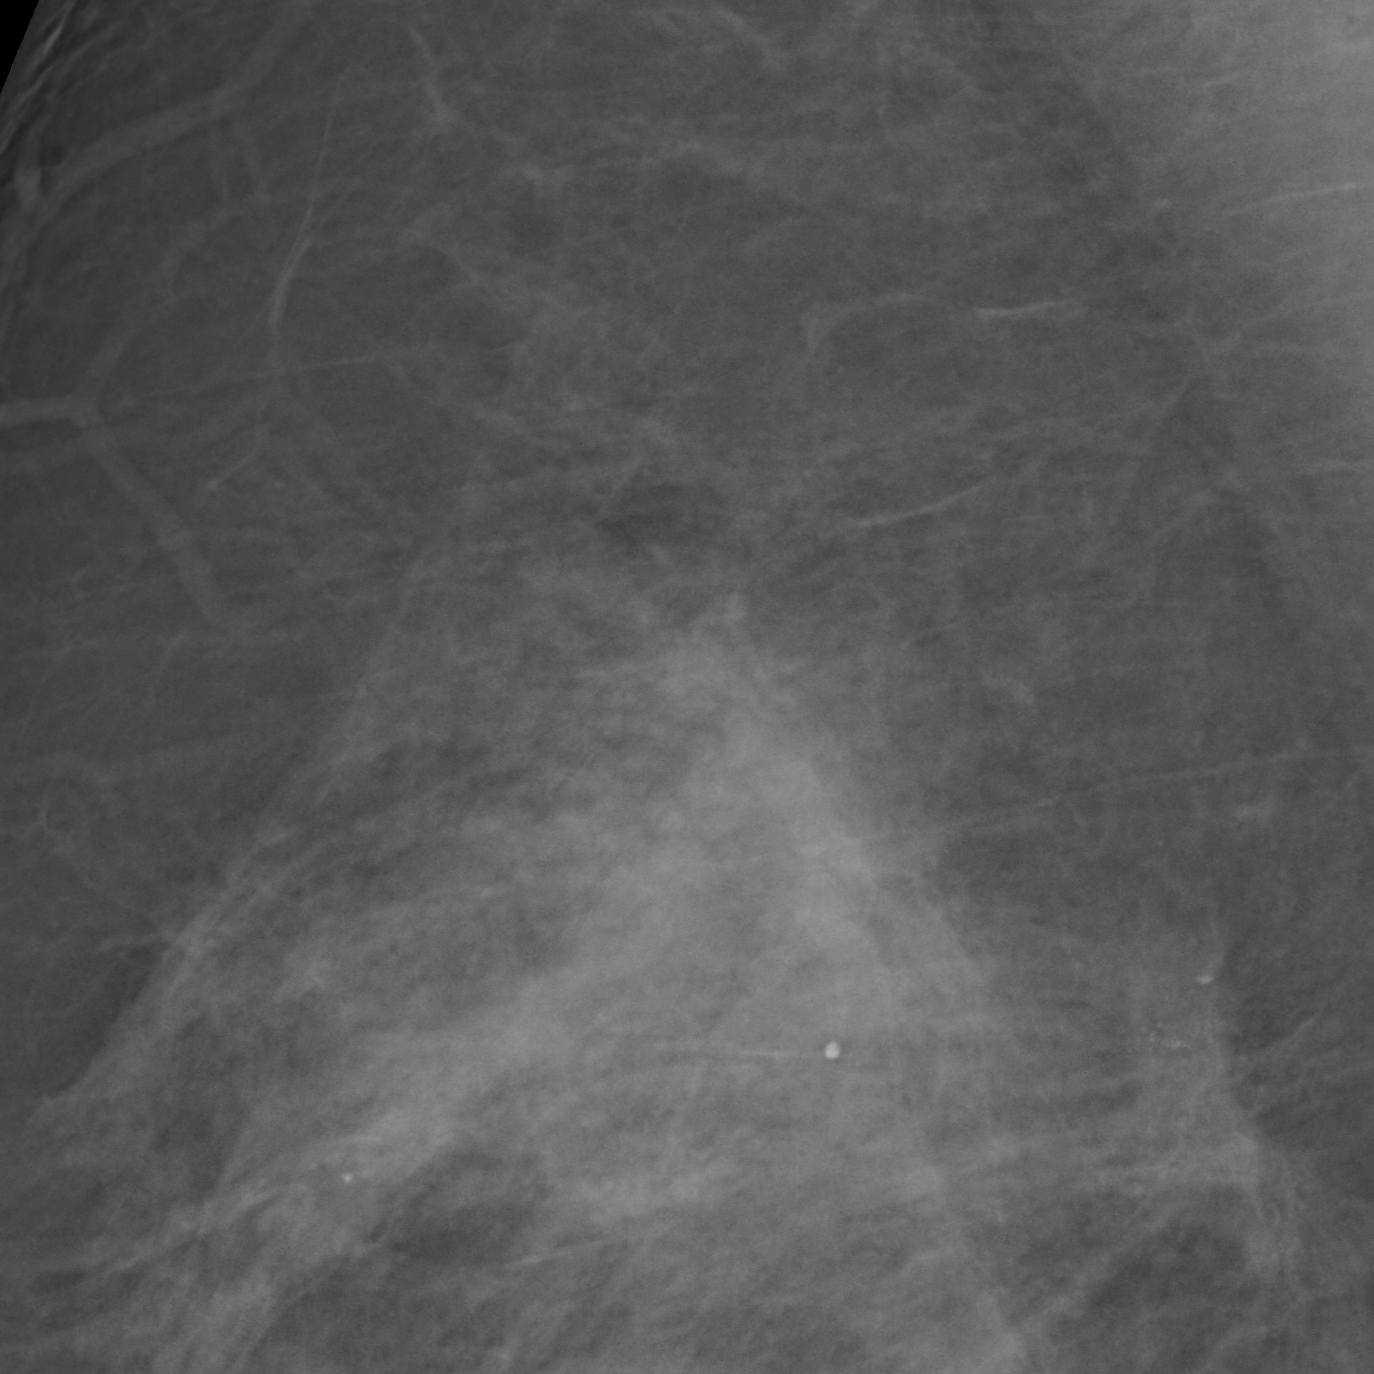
This image is cropped from a mammogram.
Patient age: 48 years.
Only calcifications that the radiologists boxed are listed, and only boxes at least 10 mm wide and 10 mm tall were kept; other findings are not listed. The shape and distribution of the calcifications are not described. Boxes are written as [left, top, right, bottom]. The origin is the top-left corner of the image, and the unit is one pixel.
{"finding": "calcifications", "boxes": [[1050, 888, 1275, 1212]]}